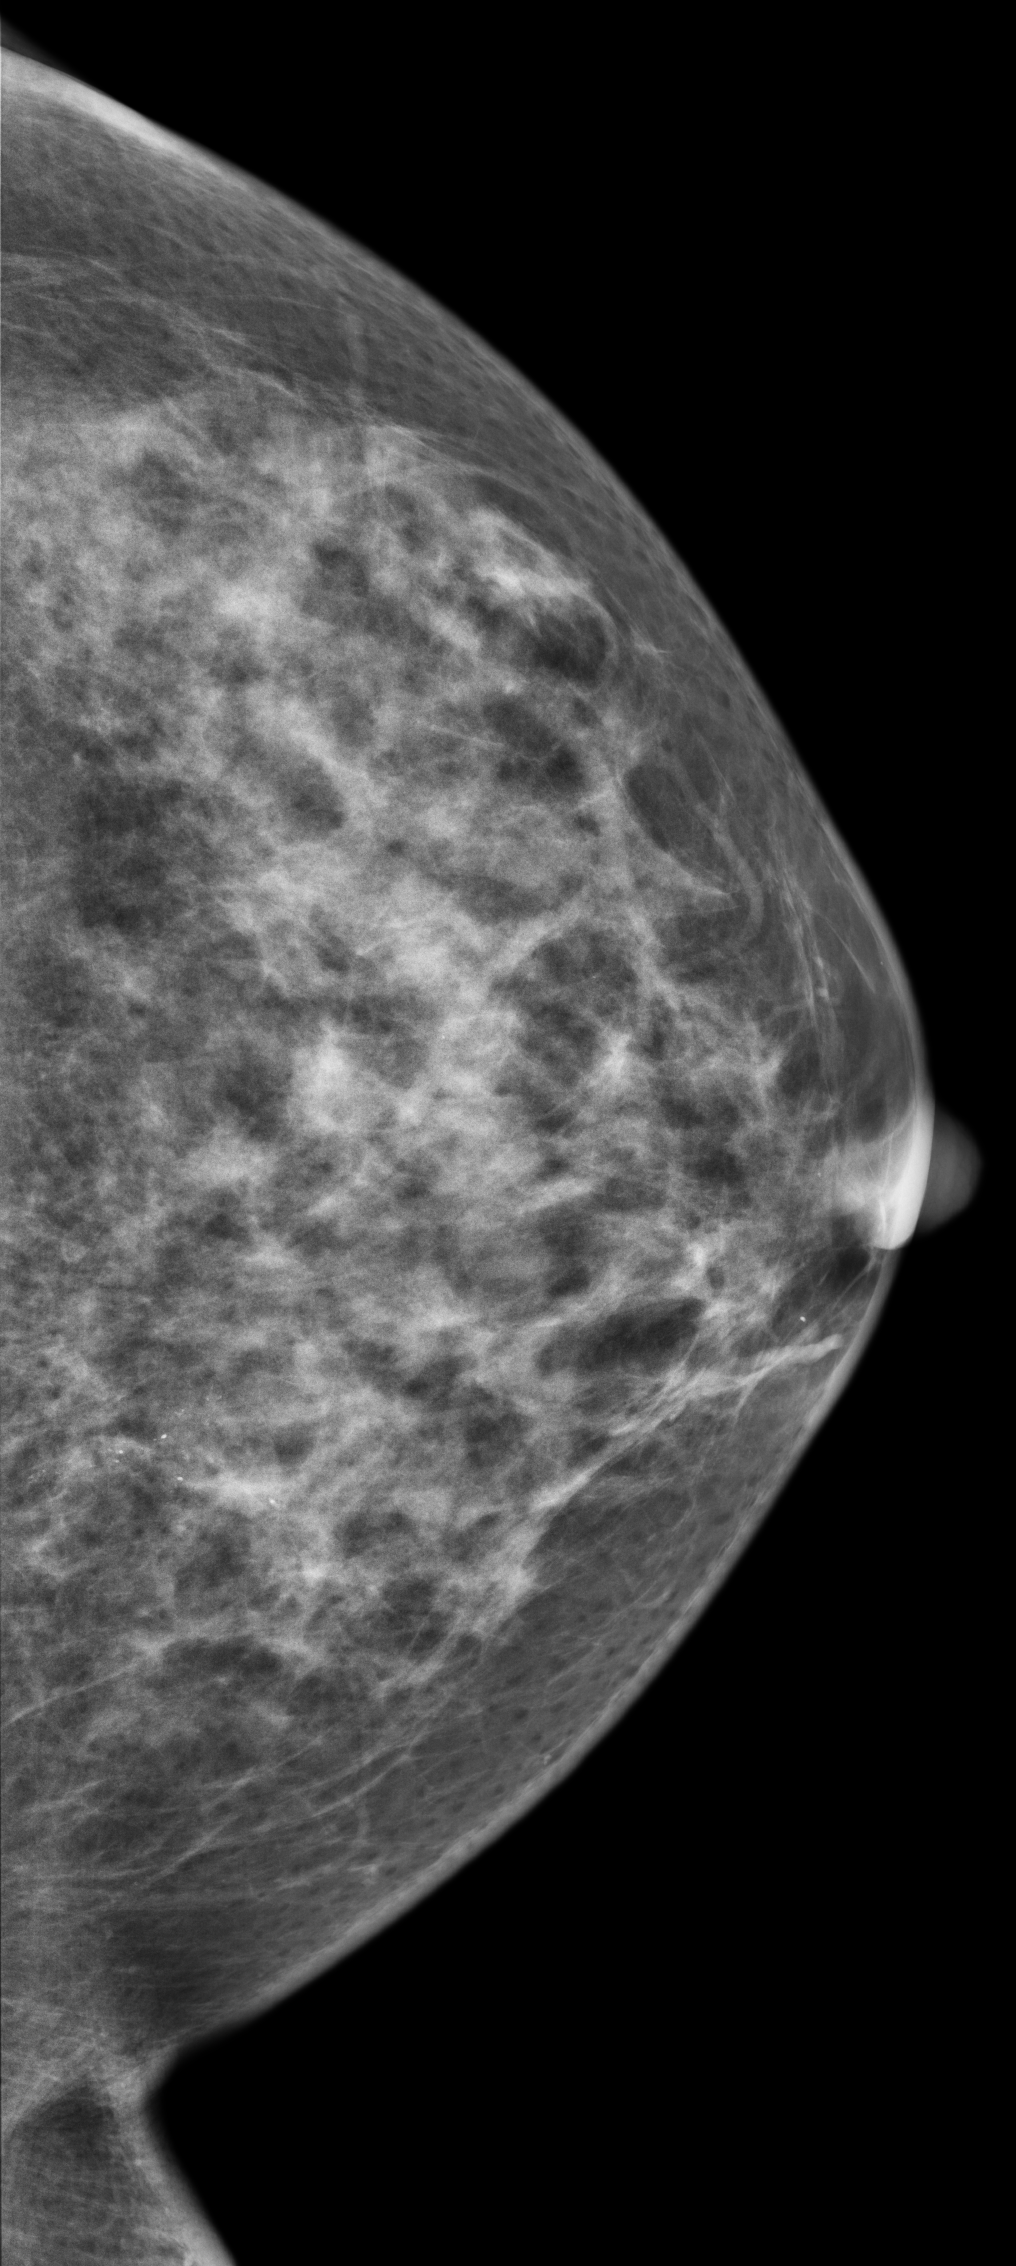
This is the craniocaudal view of the left breast.
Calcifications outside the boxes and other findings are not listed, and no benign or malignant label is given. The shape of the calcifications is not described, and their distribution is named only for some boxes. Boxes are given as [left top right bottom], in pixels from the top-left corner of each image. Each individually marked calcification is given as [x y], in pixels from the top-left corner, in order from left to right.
In image 1, one box marks microcalcifications, at [1 1369 320 1544].
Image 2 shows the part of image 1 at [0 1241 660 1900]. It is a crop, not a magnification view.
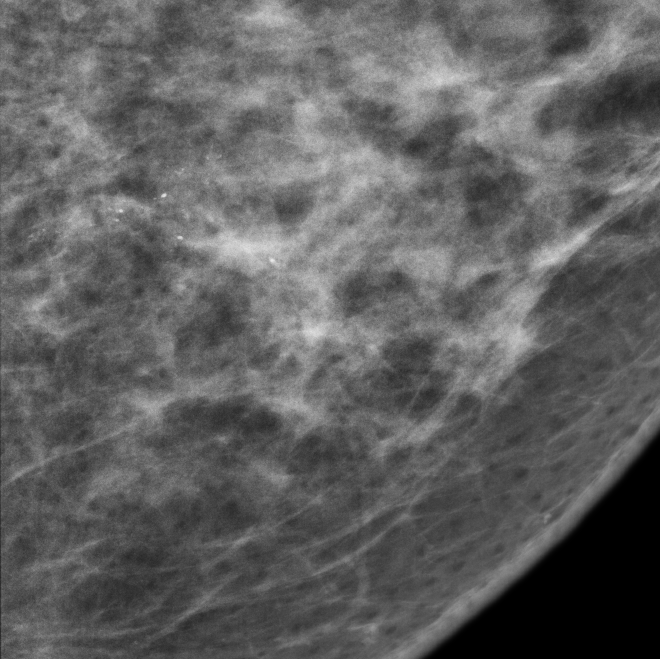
The radiologists marked microcalcifications in image 2: [1 128 320 303].
The radiologists marked 14 calcifications individually in image 2, at [31 236], [43 229], [56 231], [65 236], [90 224], [116 220], [120 210], [154 198], [164 195], [180 237], [182 169], [207 157], [211 146], [220 155].